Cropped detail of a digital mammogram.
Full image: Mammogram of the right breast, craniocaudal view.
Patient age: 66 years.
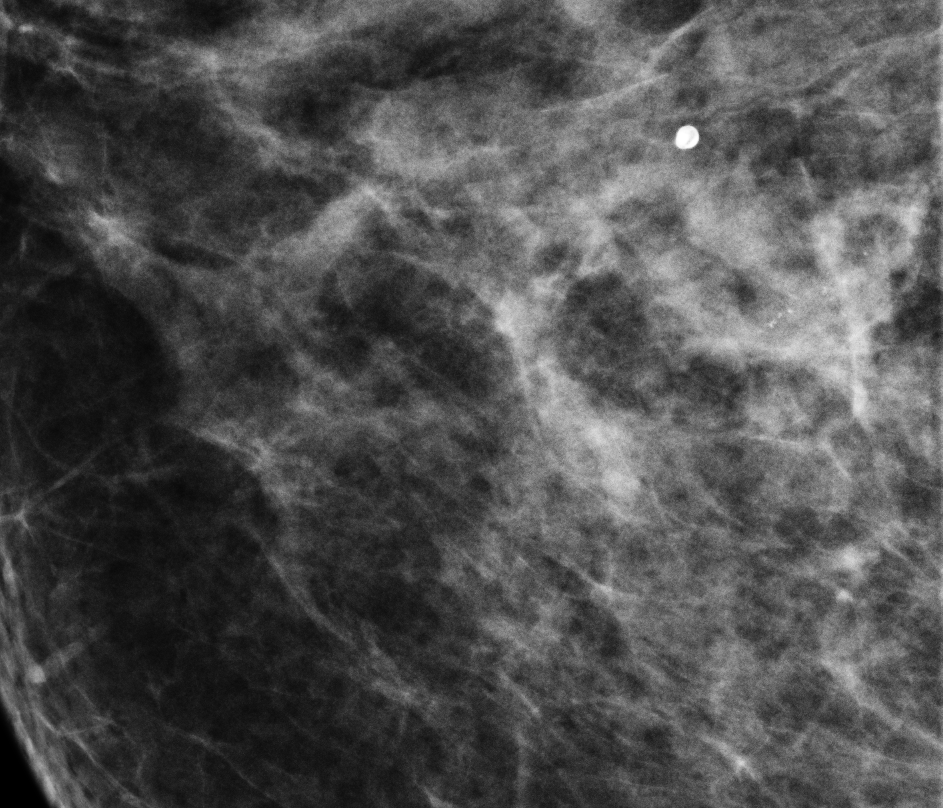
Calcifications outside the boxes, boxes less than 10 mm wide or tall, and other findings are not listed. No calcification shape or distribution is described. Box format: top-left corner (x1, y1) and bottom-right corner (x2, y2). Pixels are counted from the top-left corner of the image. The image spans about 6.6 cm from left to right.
The radiologists marked calcifications: (x1=710, y1=173, x2=943, y2=359).
Size of the box: about 16 x 13 mm (width x height).